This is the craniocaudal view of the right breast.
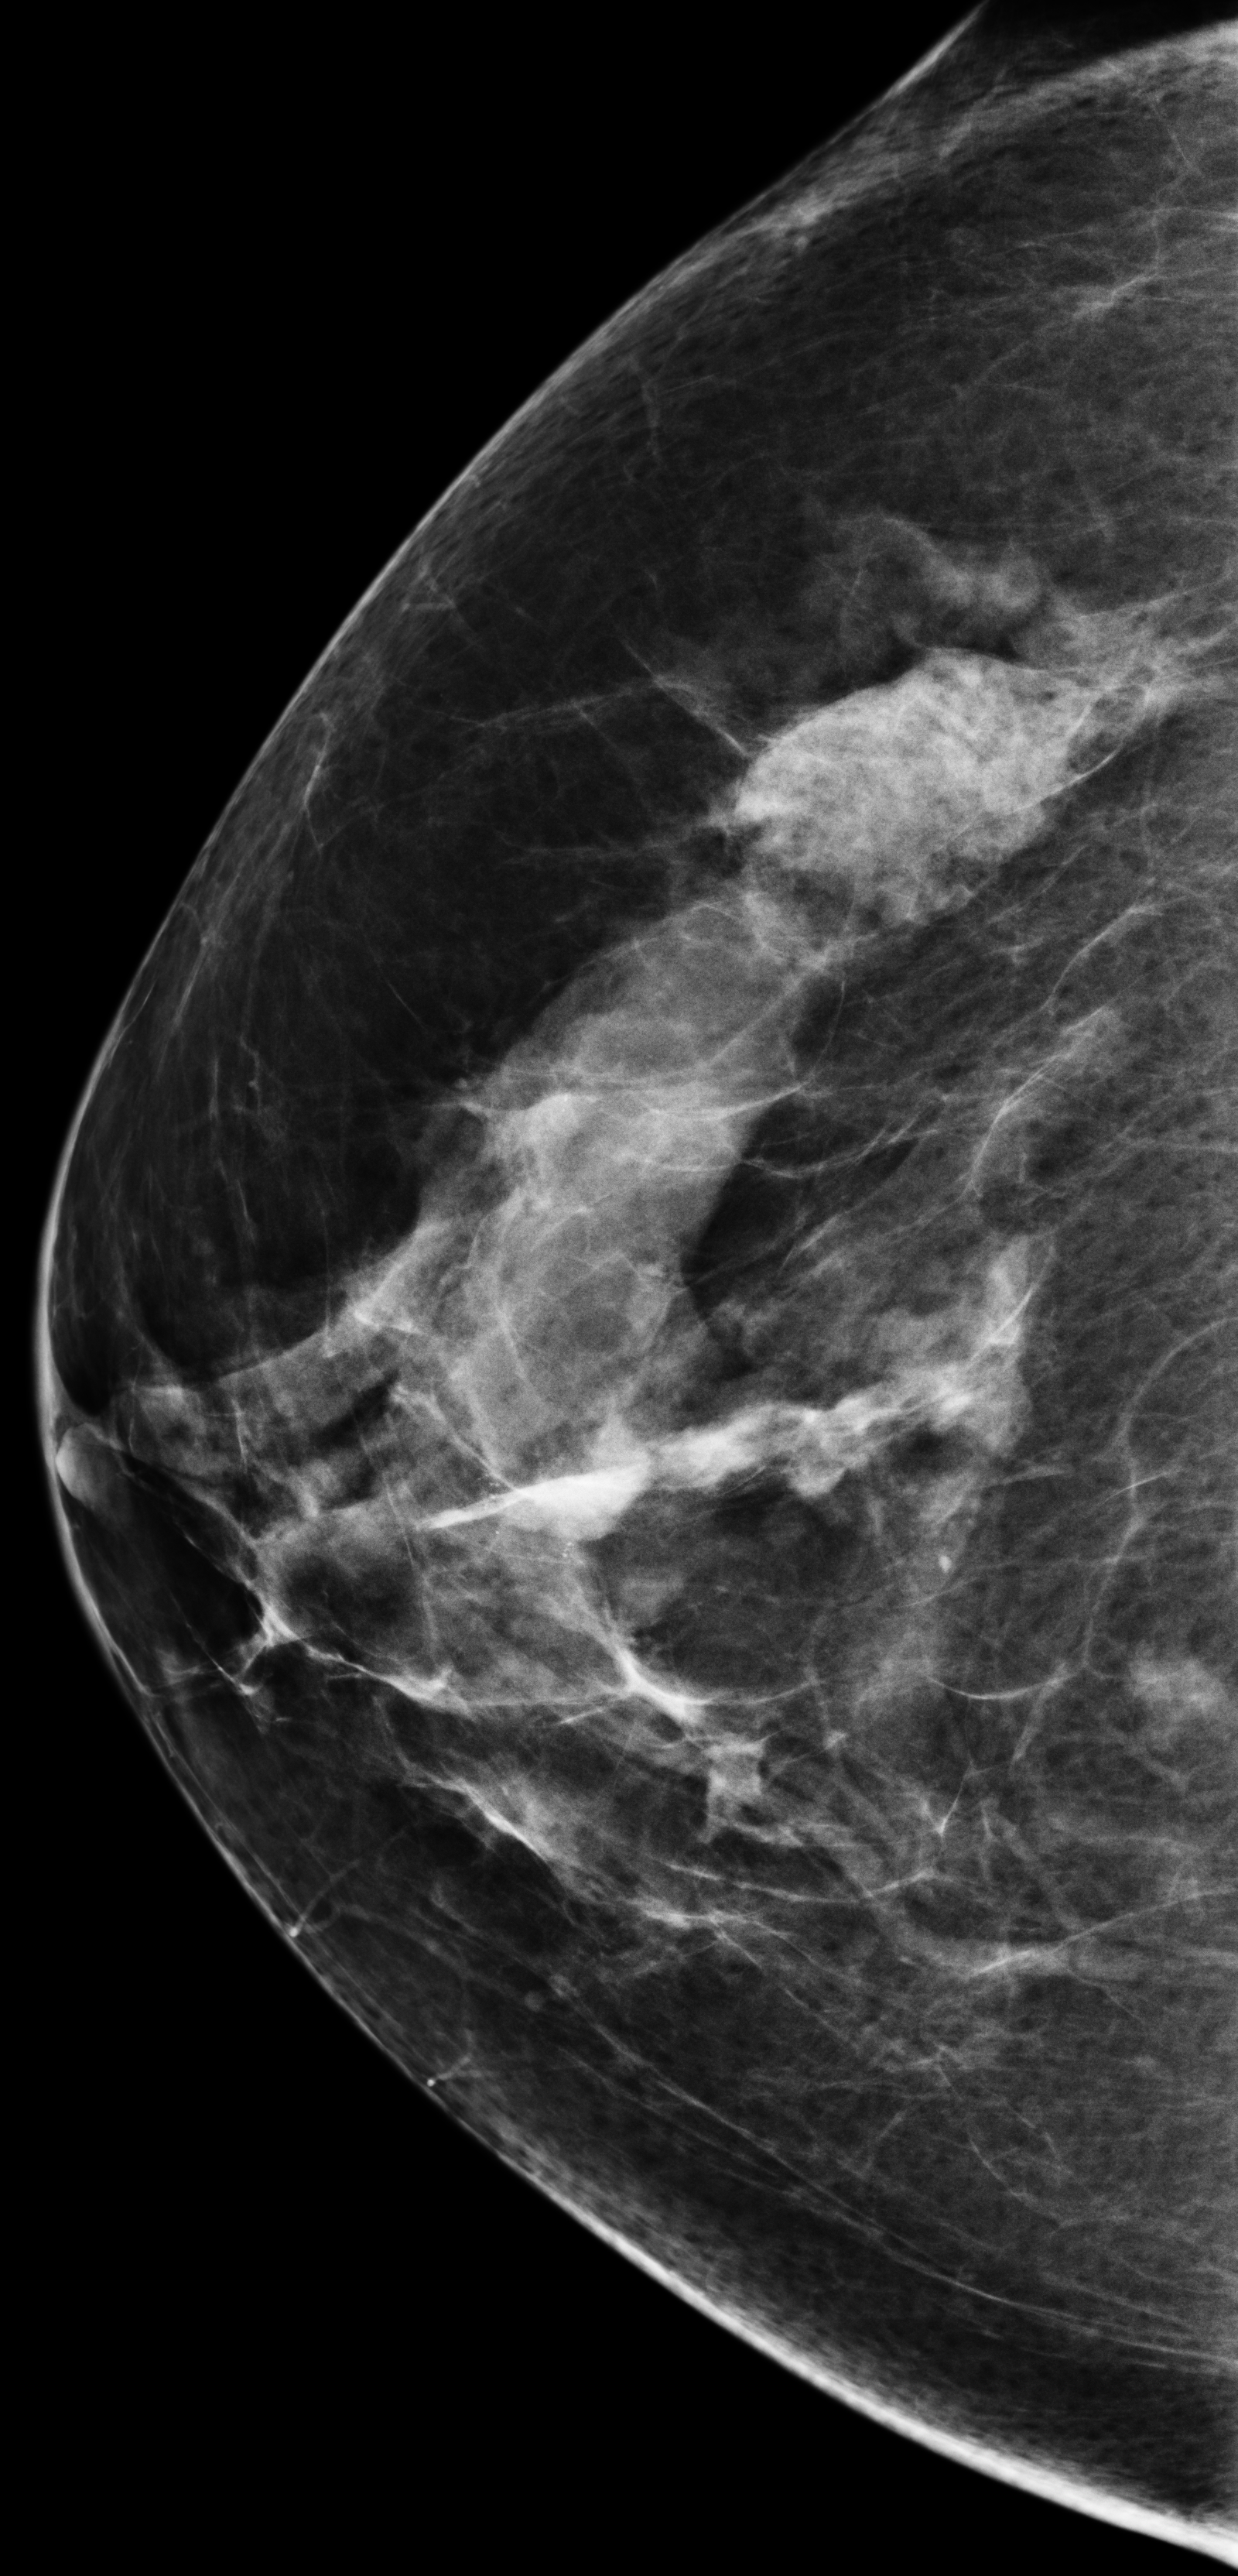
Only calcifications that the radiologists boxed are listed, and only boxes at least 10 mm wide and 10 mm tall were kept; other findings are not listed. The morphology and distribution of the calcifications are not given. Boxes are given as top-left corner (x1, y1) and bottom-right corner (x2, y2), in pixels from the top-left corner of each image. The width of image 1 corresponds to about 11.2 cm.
In image 1, one box marks microcalcifications, at (x1=462, y1=1450, x2=607, y2=1578).
The box measures about 13 x 12 mm (width x height).
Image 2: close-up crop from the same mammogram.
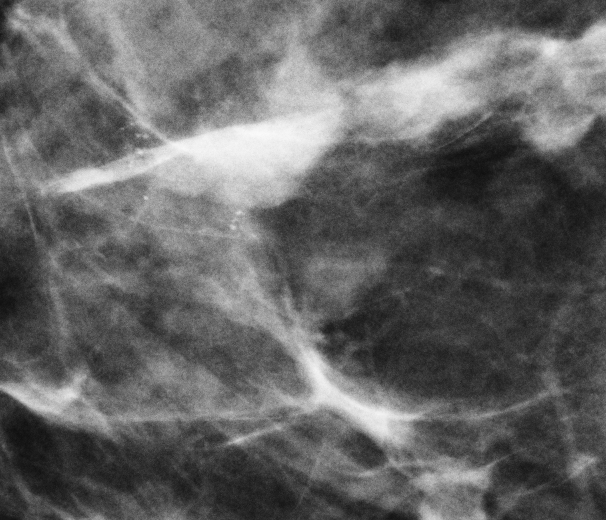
In image 2, the box around the marked calcifications lies at (x1=100, y1=91, x2=287, y2=257).